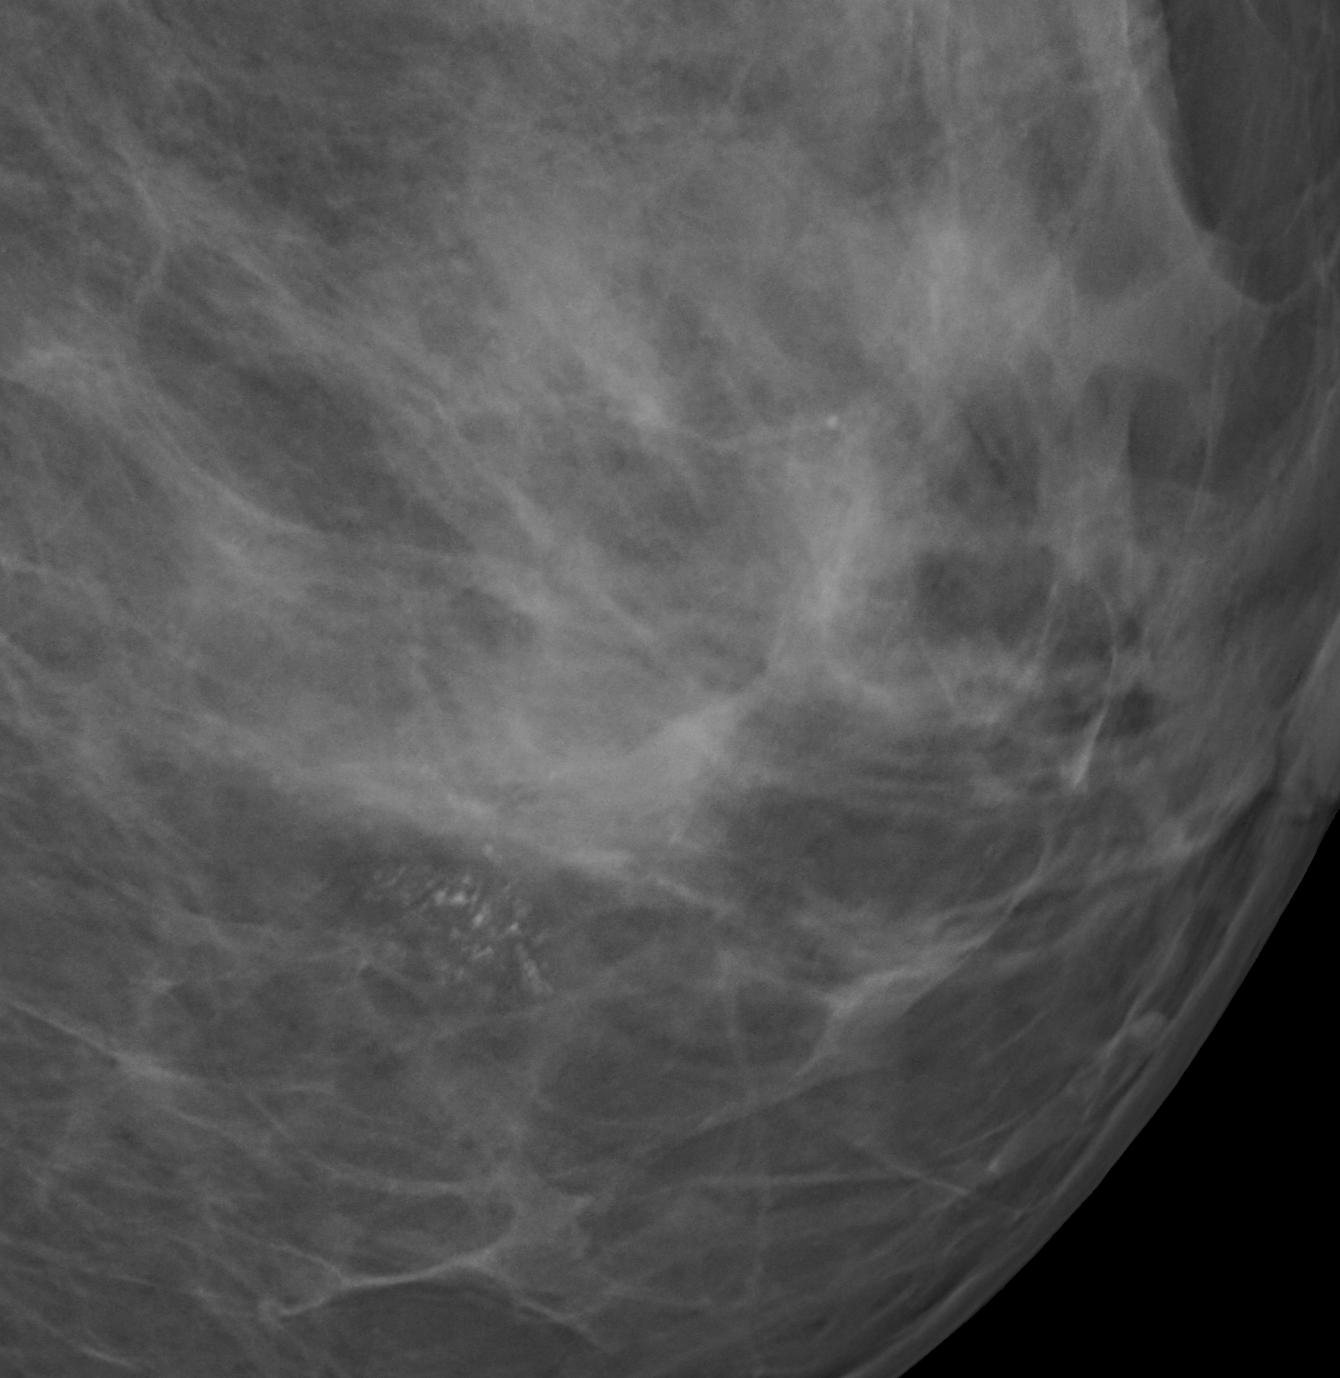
Part of a mammogram, cropped from the full view.
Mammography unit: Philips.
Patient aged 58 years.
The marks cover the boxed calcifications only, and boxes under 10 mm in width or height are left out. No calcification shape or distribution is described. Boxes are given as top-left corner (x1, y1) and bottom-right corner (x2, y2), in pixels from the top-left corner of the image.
Calcifications are marked (one box): (x1=166, y1=728, x2=629, y2=1026).